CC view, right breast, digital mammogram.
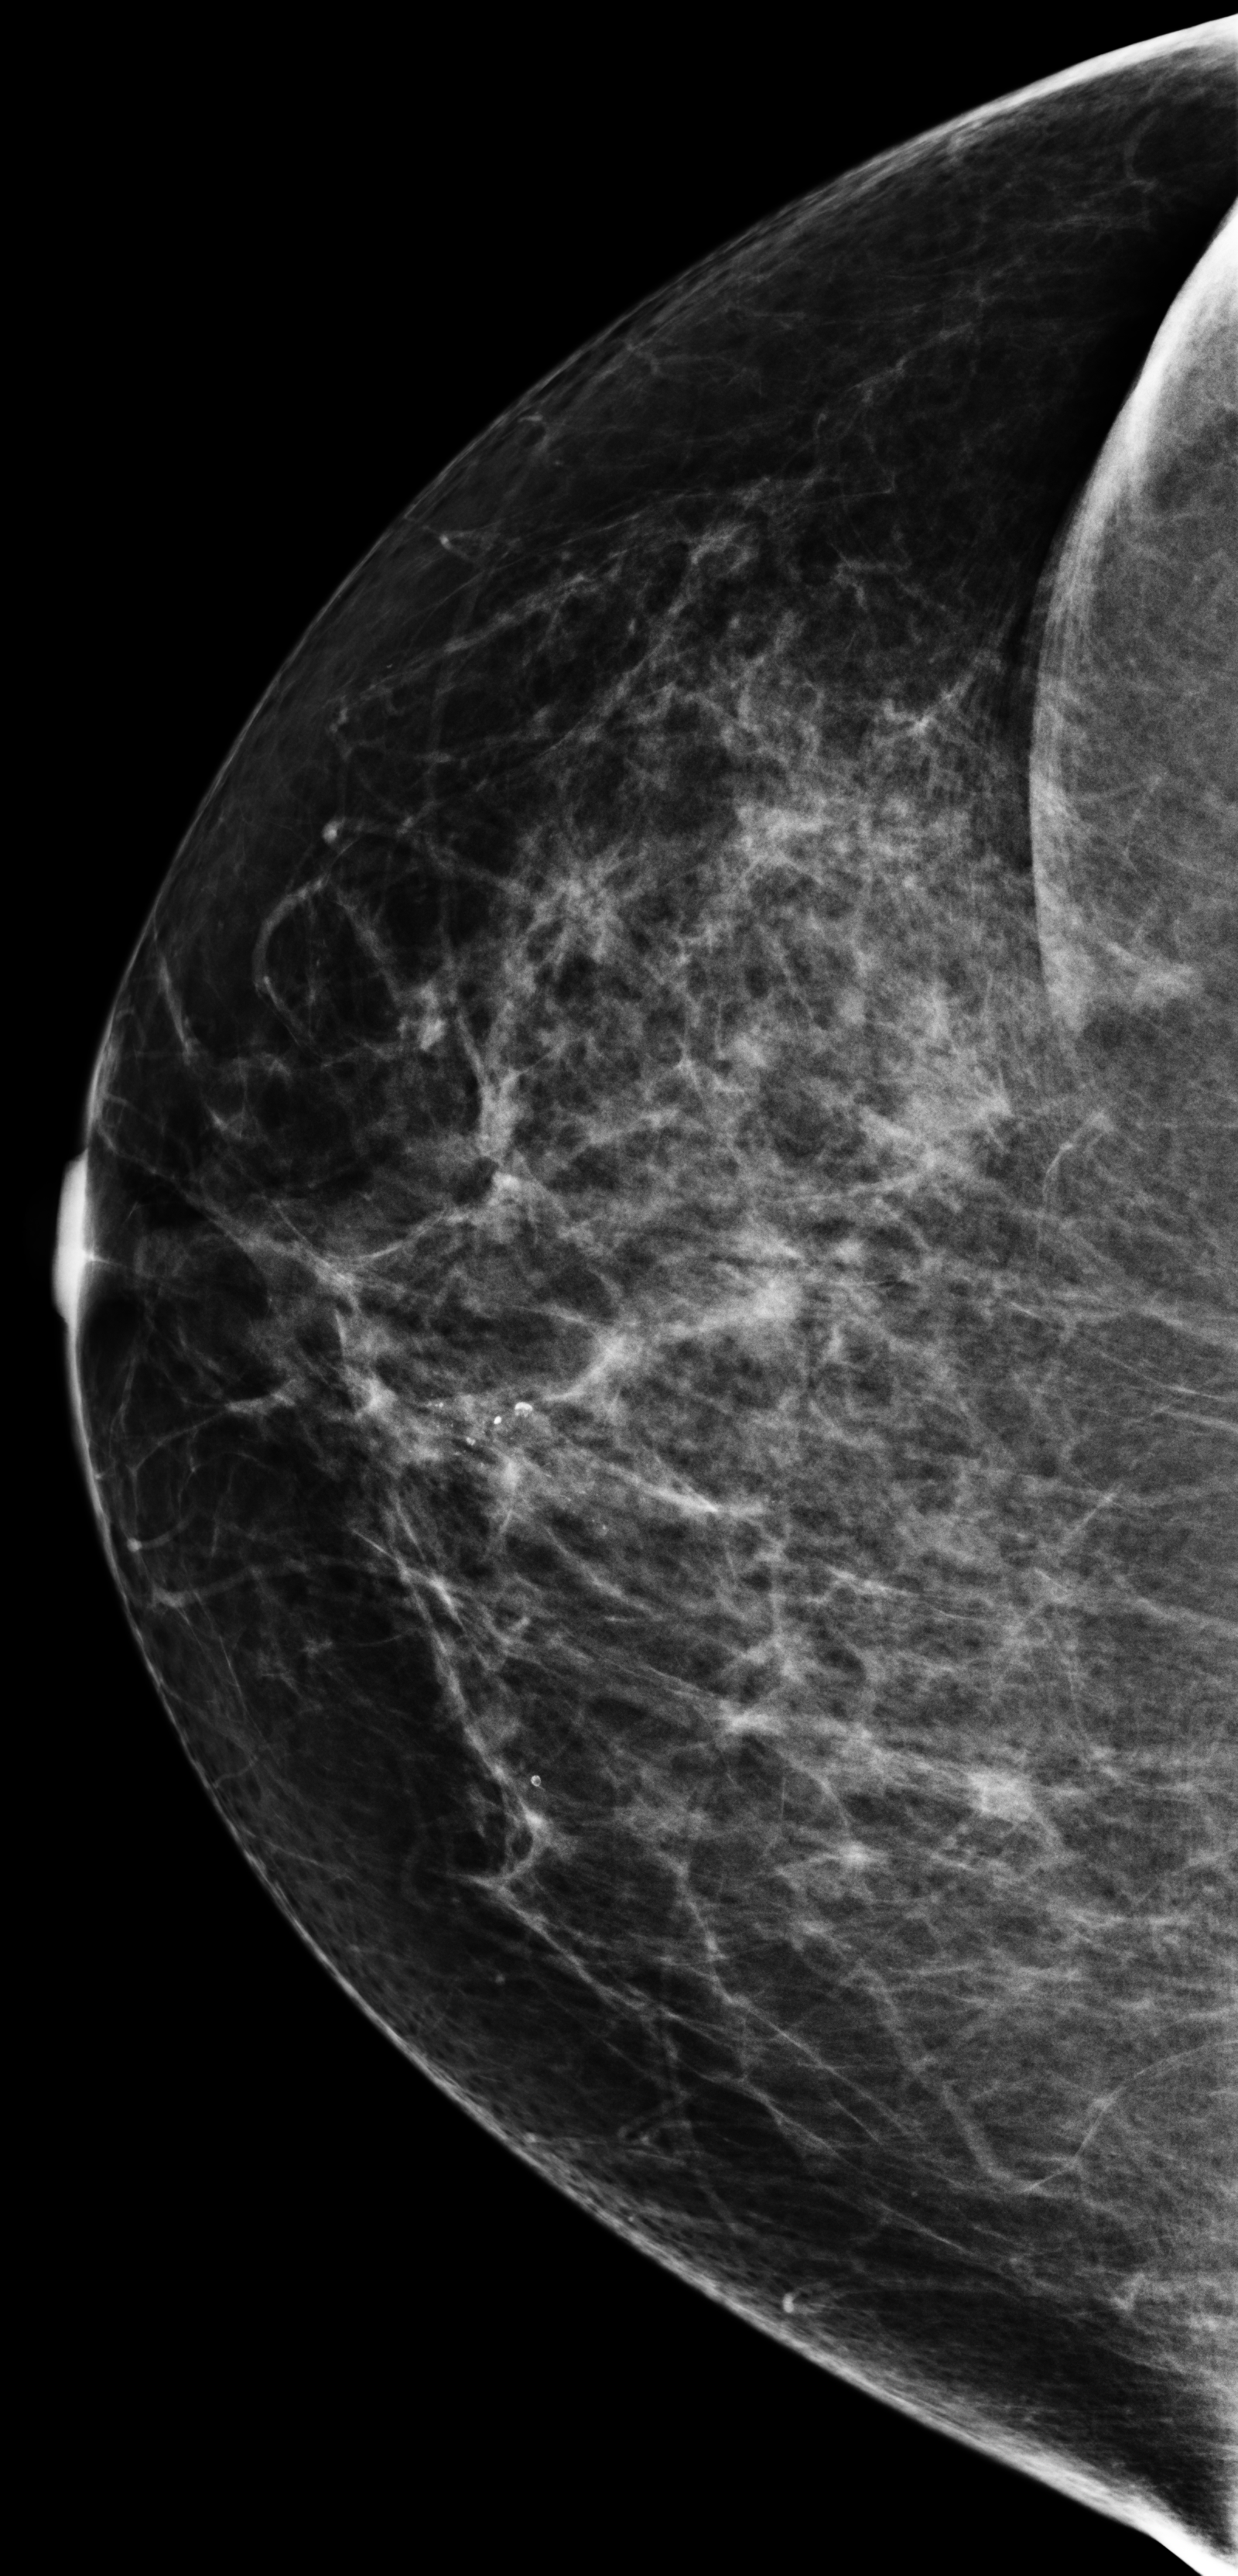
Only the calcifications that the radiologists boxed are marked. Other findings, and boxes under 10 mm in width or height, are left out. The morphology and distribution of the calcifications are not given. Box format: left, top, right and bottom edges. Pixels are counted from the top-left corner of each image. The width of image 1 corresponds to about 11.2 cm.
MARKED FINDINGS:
Marked in image 1: calcifications, at {"left": 395, "top": 1361, "right": 624, "bottom": 1546}.
The box measures about 21 x 17 mm (width x height).
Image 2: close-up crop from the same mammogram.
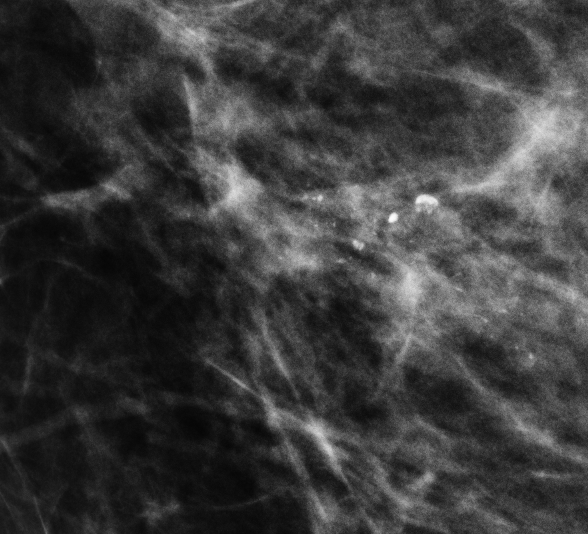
Marked in image 2: calcifications, at {"left": 260, "top": 141, "right": 557, "bottom": 380}.